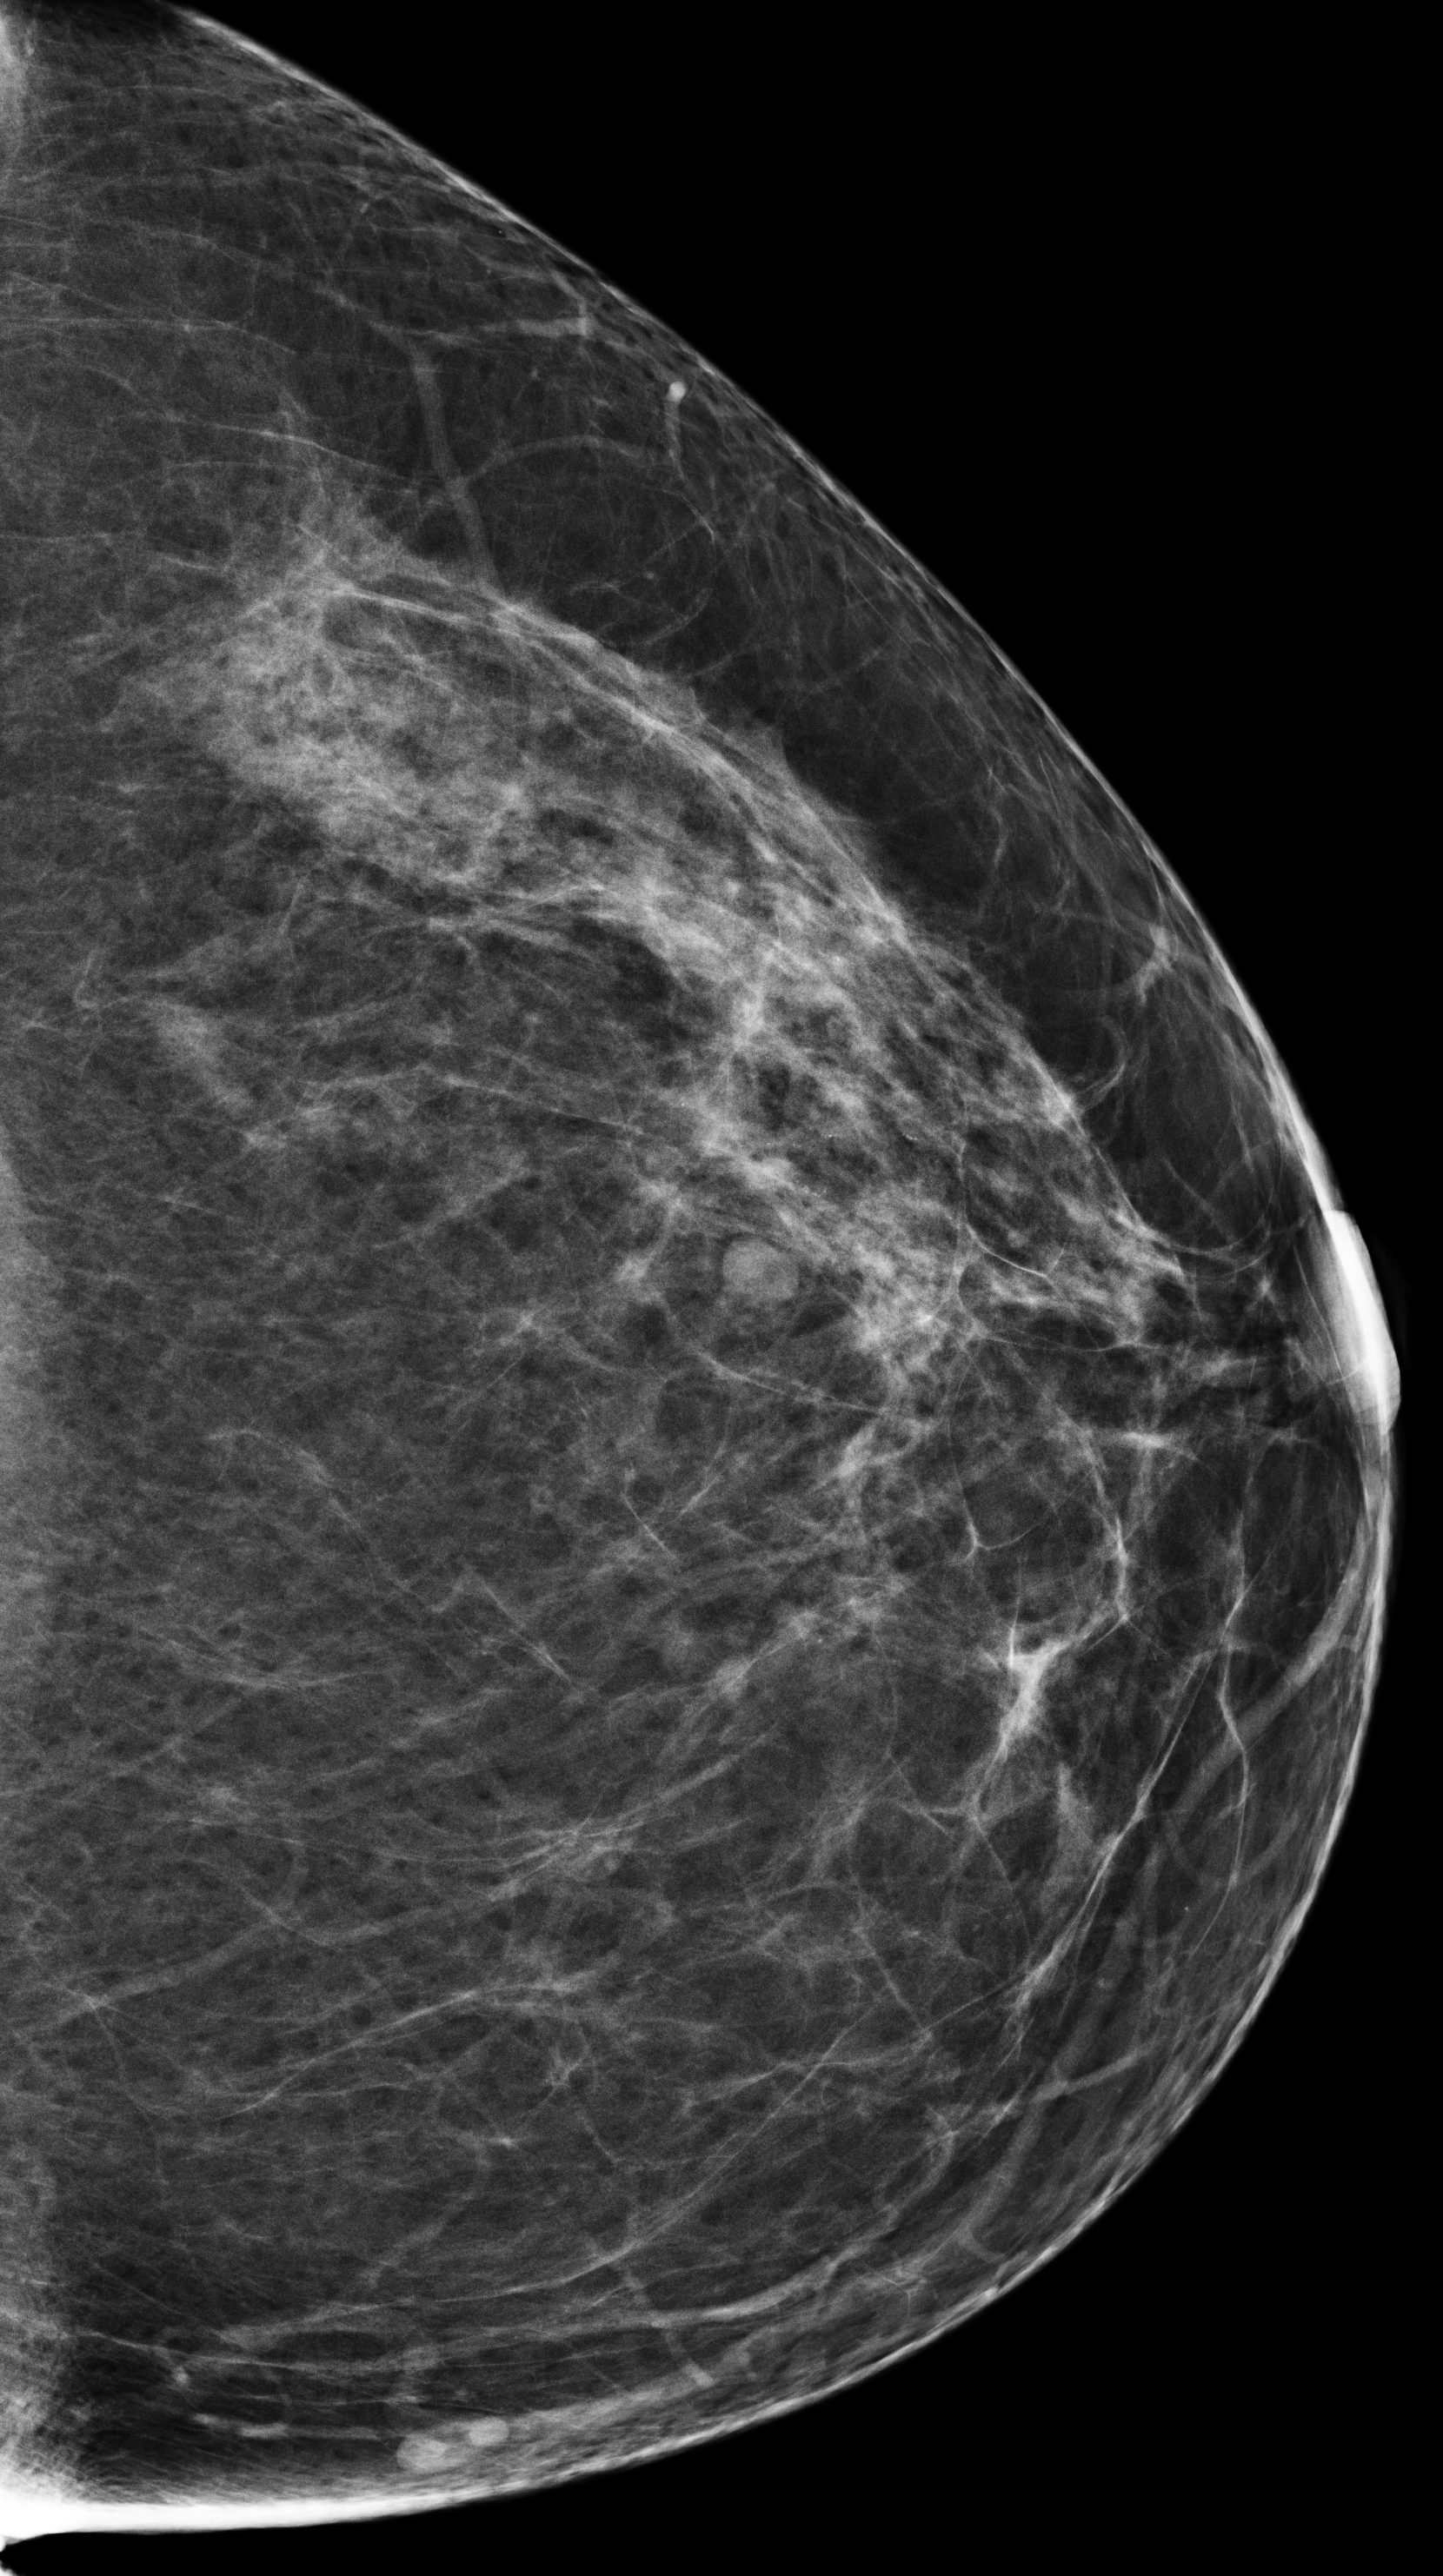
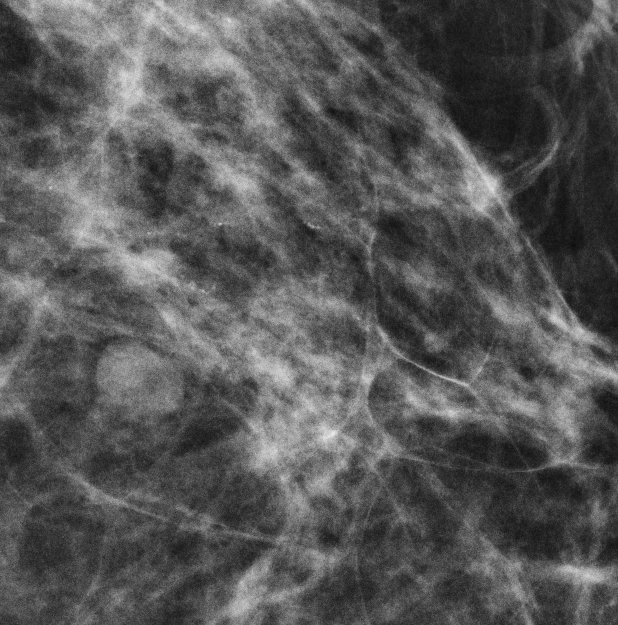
Digital mammography, left breast, CC projection.
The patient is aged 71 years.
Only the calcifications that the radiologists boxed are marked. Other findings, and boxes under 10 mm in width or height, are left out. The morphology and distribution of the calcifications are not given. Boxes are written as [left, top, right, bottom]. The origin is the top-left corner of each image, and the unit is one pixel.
{"image": 1, "finding": "microcalcifications", "boxes": [[699, 1121, 939, 1252]]}
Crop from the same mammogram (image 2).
{"image": 2, "finding": "microcalcifications", "boxes": [[69, 207, 345, 358]]}